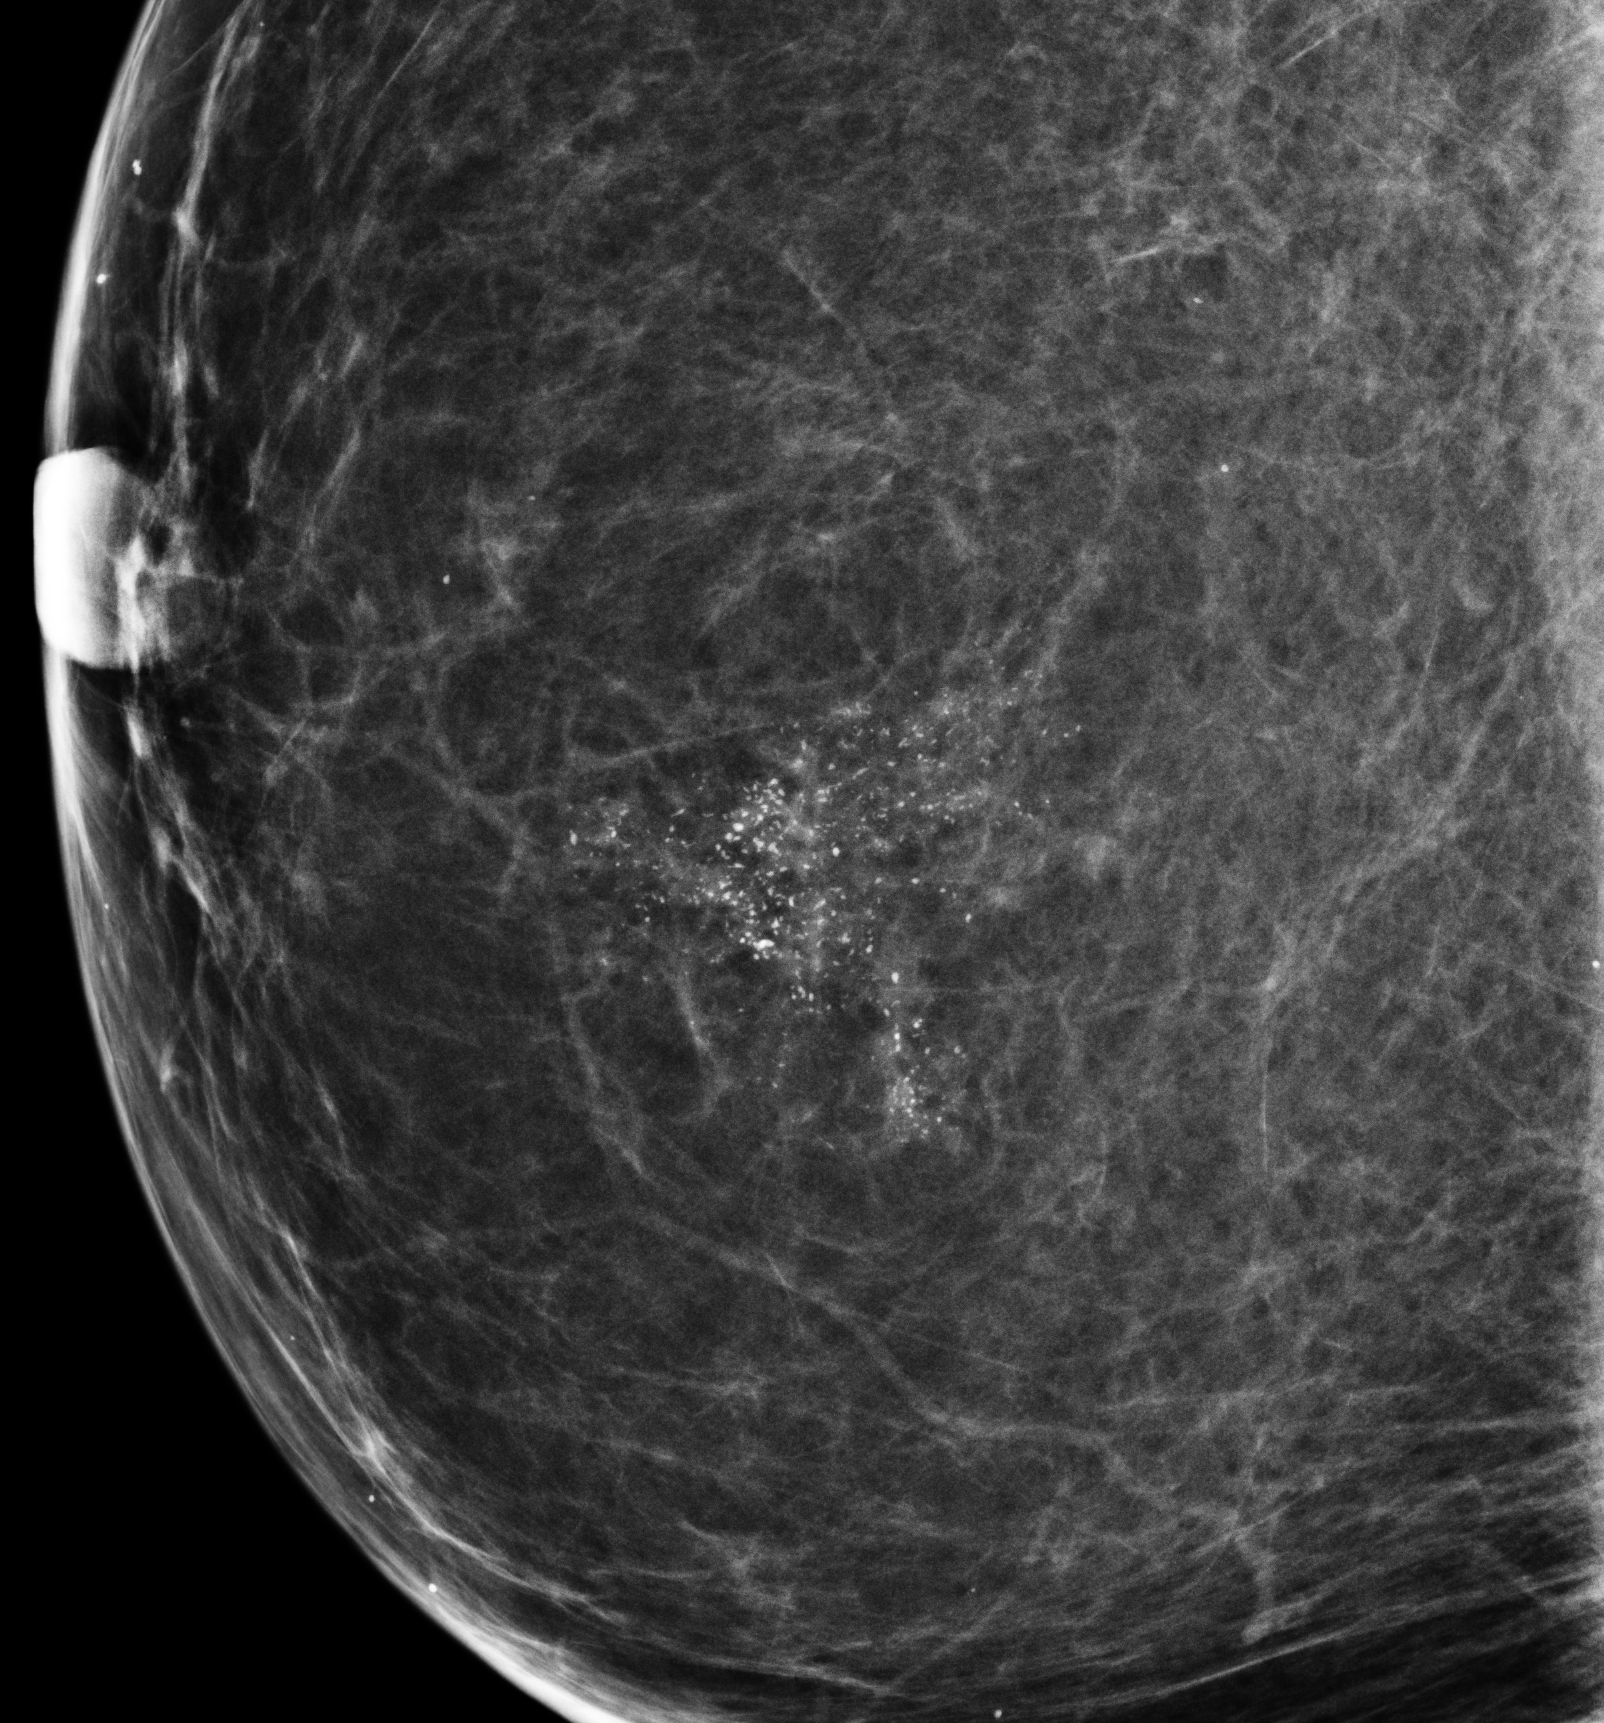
Close-up crop from a mammogram.
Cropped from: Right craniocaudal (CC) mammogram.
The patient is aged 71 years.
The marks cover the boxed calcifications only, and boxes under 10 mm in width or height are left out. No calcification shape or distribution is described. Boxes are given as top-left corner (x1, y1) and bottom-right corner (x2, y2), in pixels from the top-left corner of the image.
{"finding": "microcalcifications", "boxes": [{"x1": 540, "y1": 639, "x2": 1154, "y2": 1156}]}